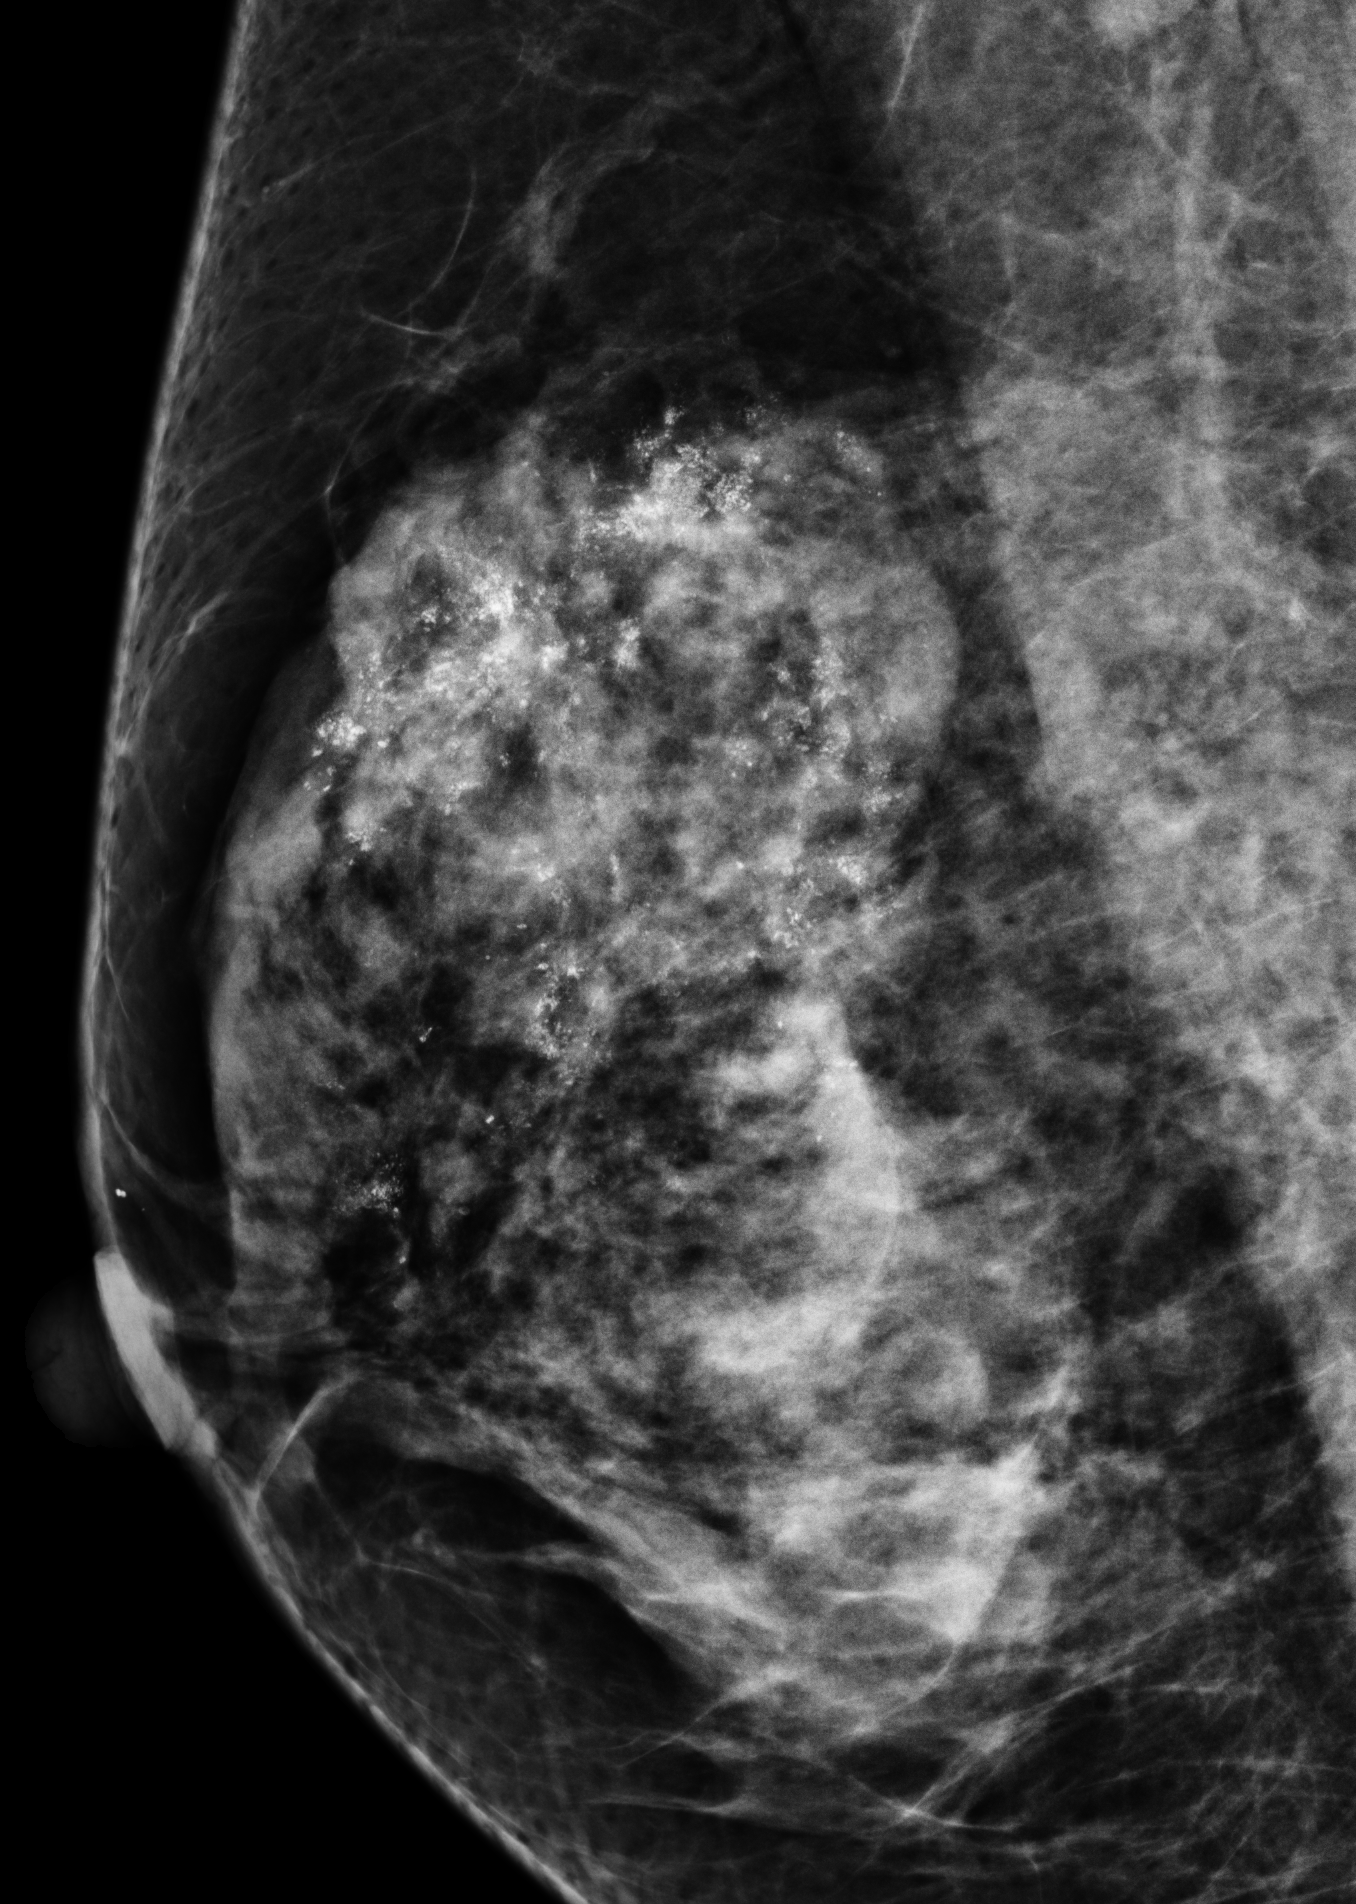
This image is cropped from a mammogram.
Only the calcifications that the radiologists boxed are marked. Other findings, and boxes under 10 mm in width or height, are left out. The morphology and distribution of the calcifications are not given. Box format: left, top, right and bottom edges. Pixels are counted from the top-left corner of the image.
Marked microcalcifications: (left=294, top=361, right=994, bottom=1377)